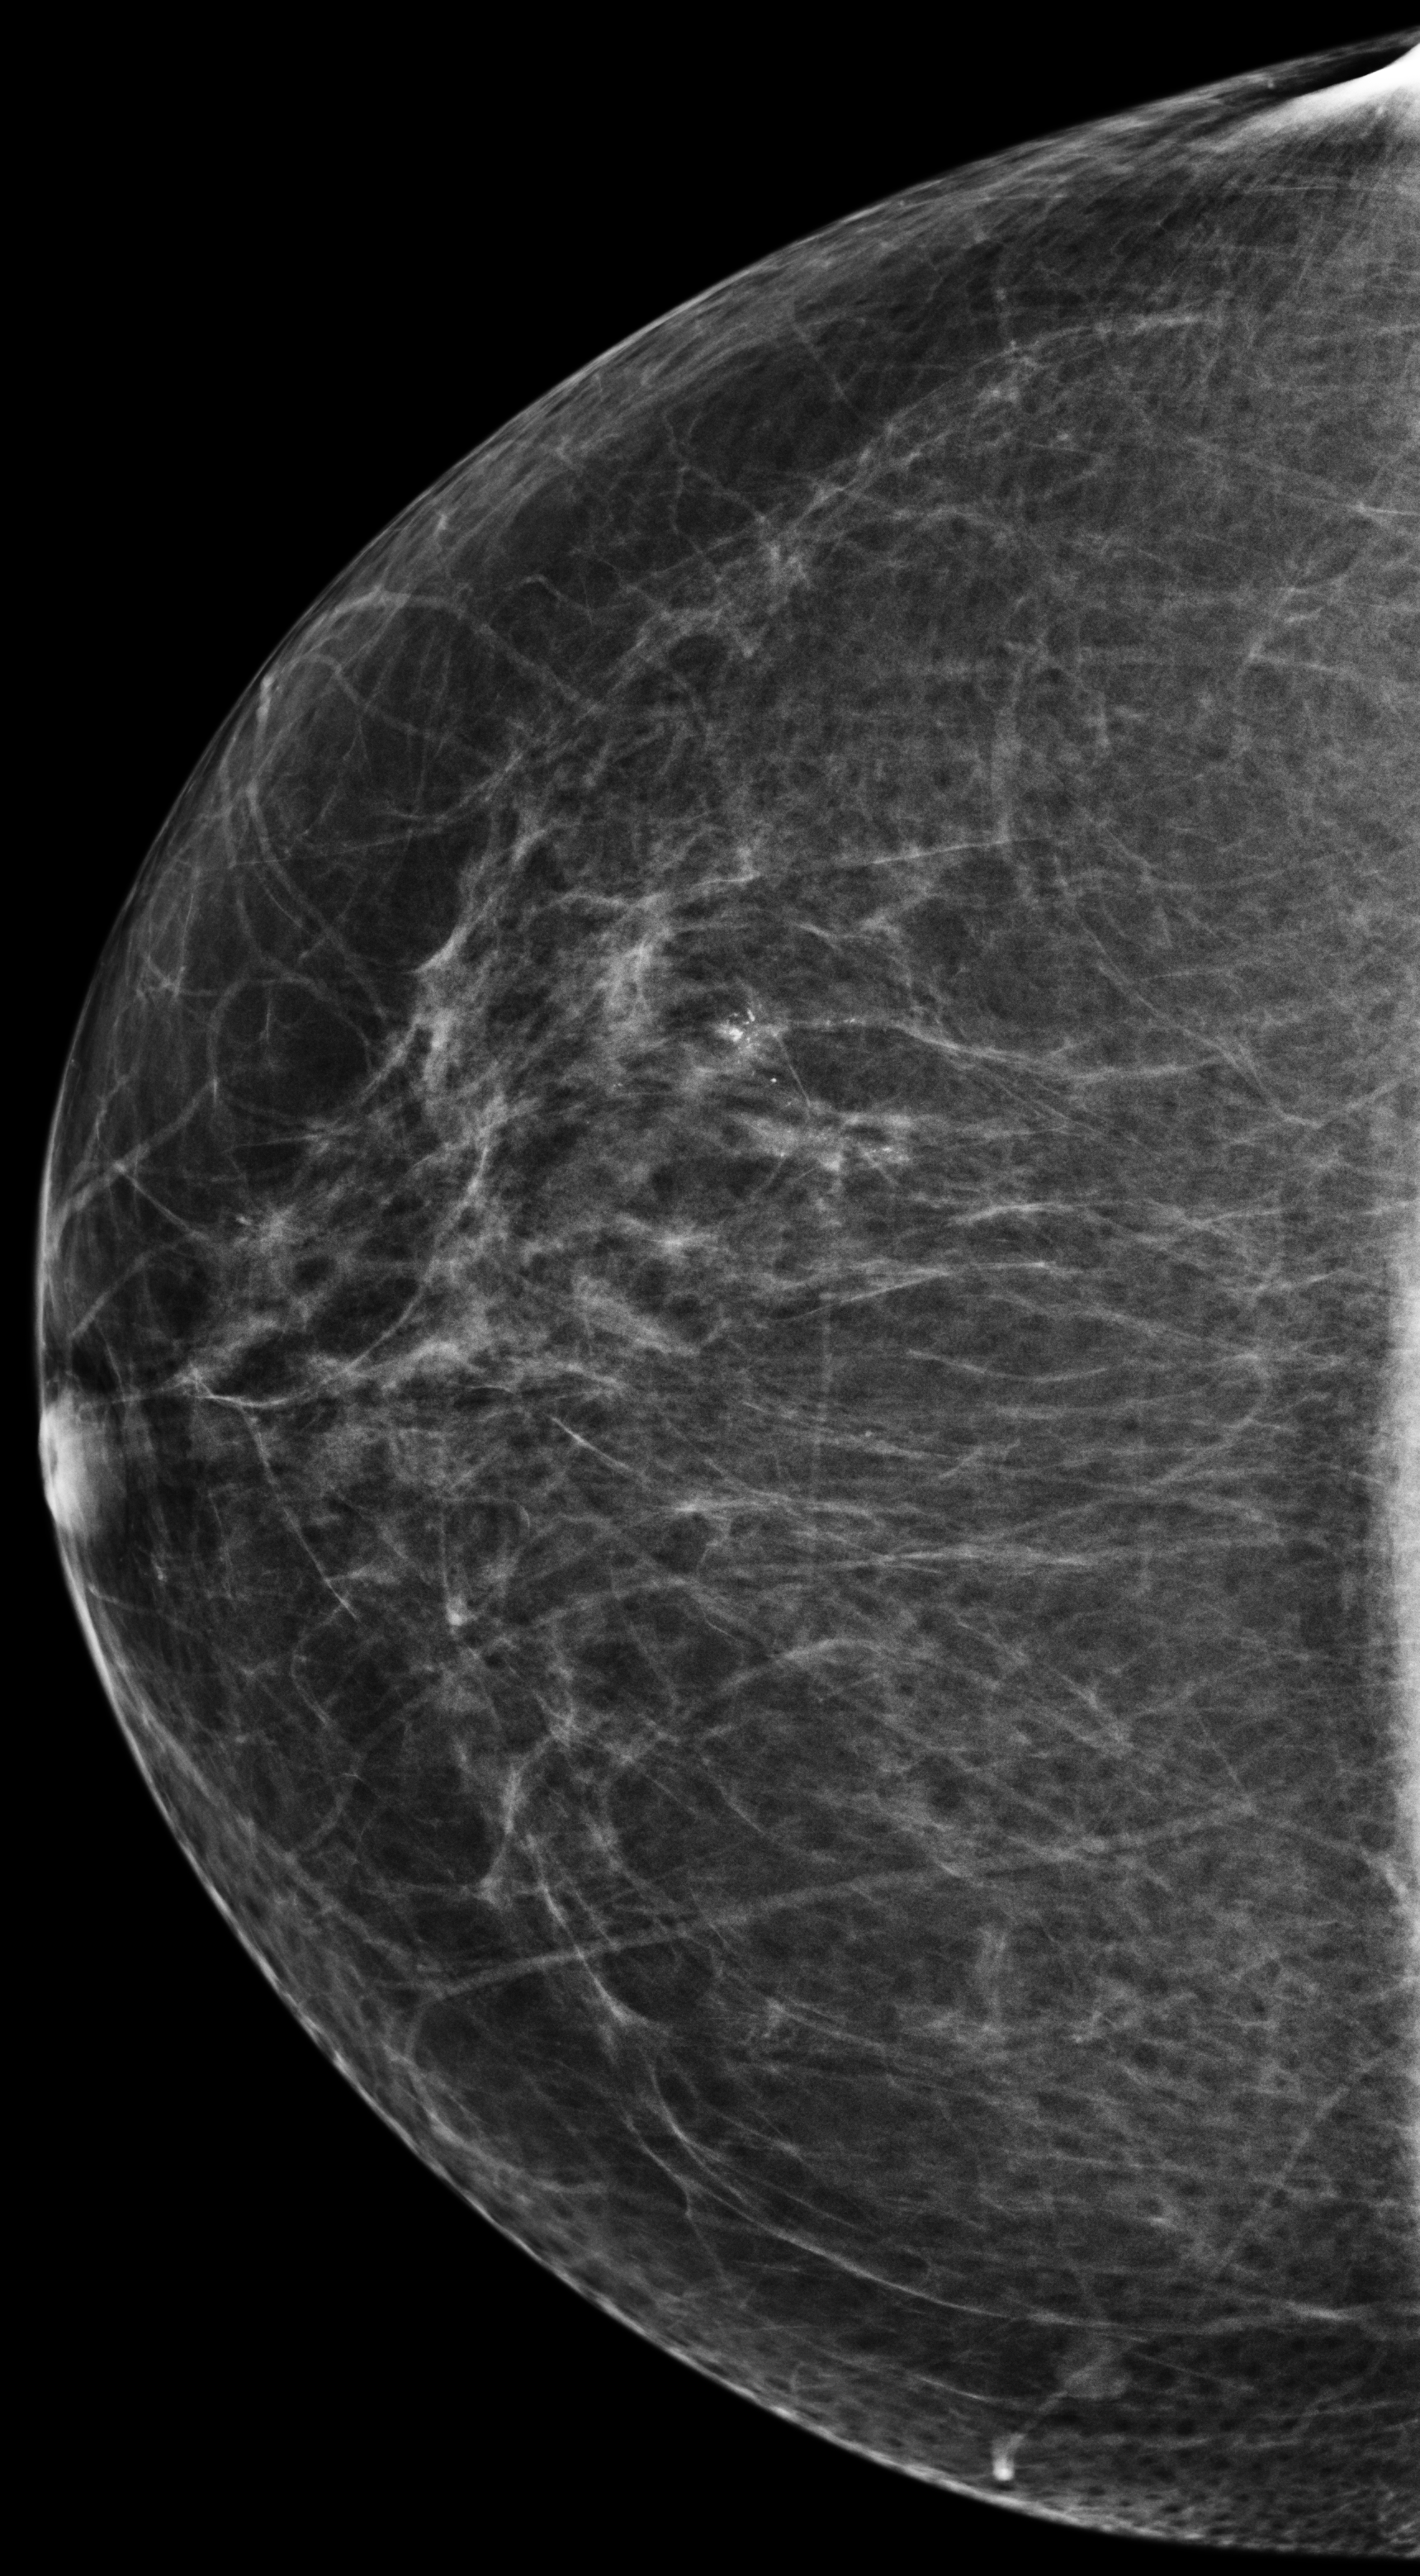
CC view, right breast, digital mammogram.
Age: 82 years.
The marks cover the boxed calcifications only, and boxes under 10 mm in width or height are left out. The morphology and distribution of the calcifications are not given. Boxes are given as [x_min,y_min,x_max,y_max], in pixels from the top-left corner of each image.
{"image": 1, "finding": "microcalcifications", "boxes": [[700,1008,917,1179]]}
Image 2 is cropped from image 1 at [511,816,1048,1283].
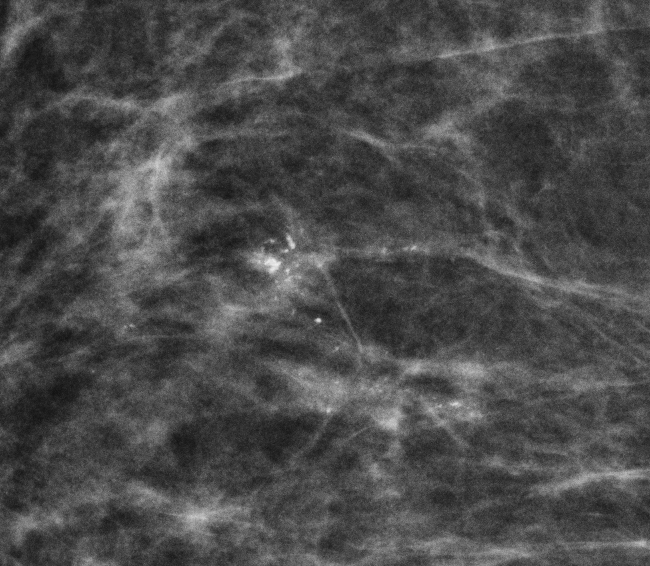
{"image": 2, "finding": "microcalcifications", "boxes": [[229,233,492,440]]}